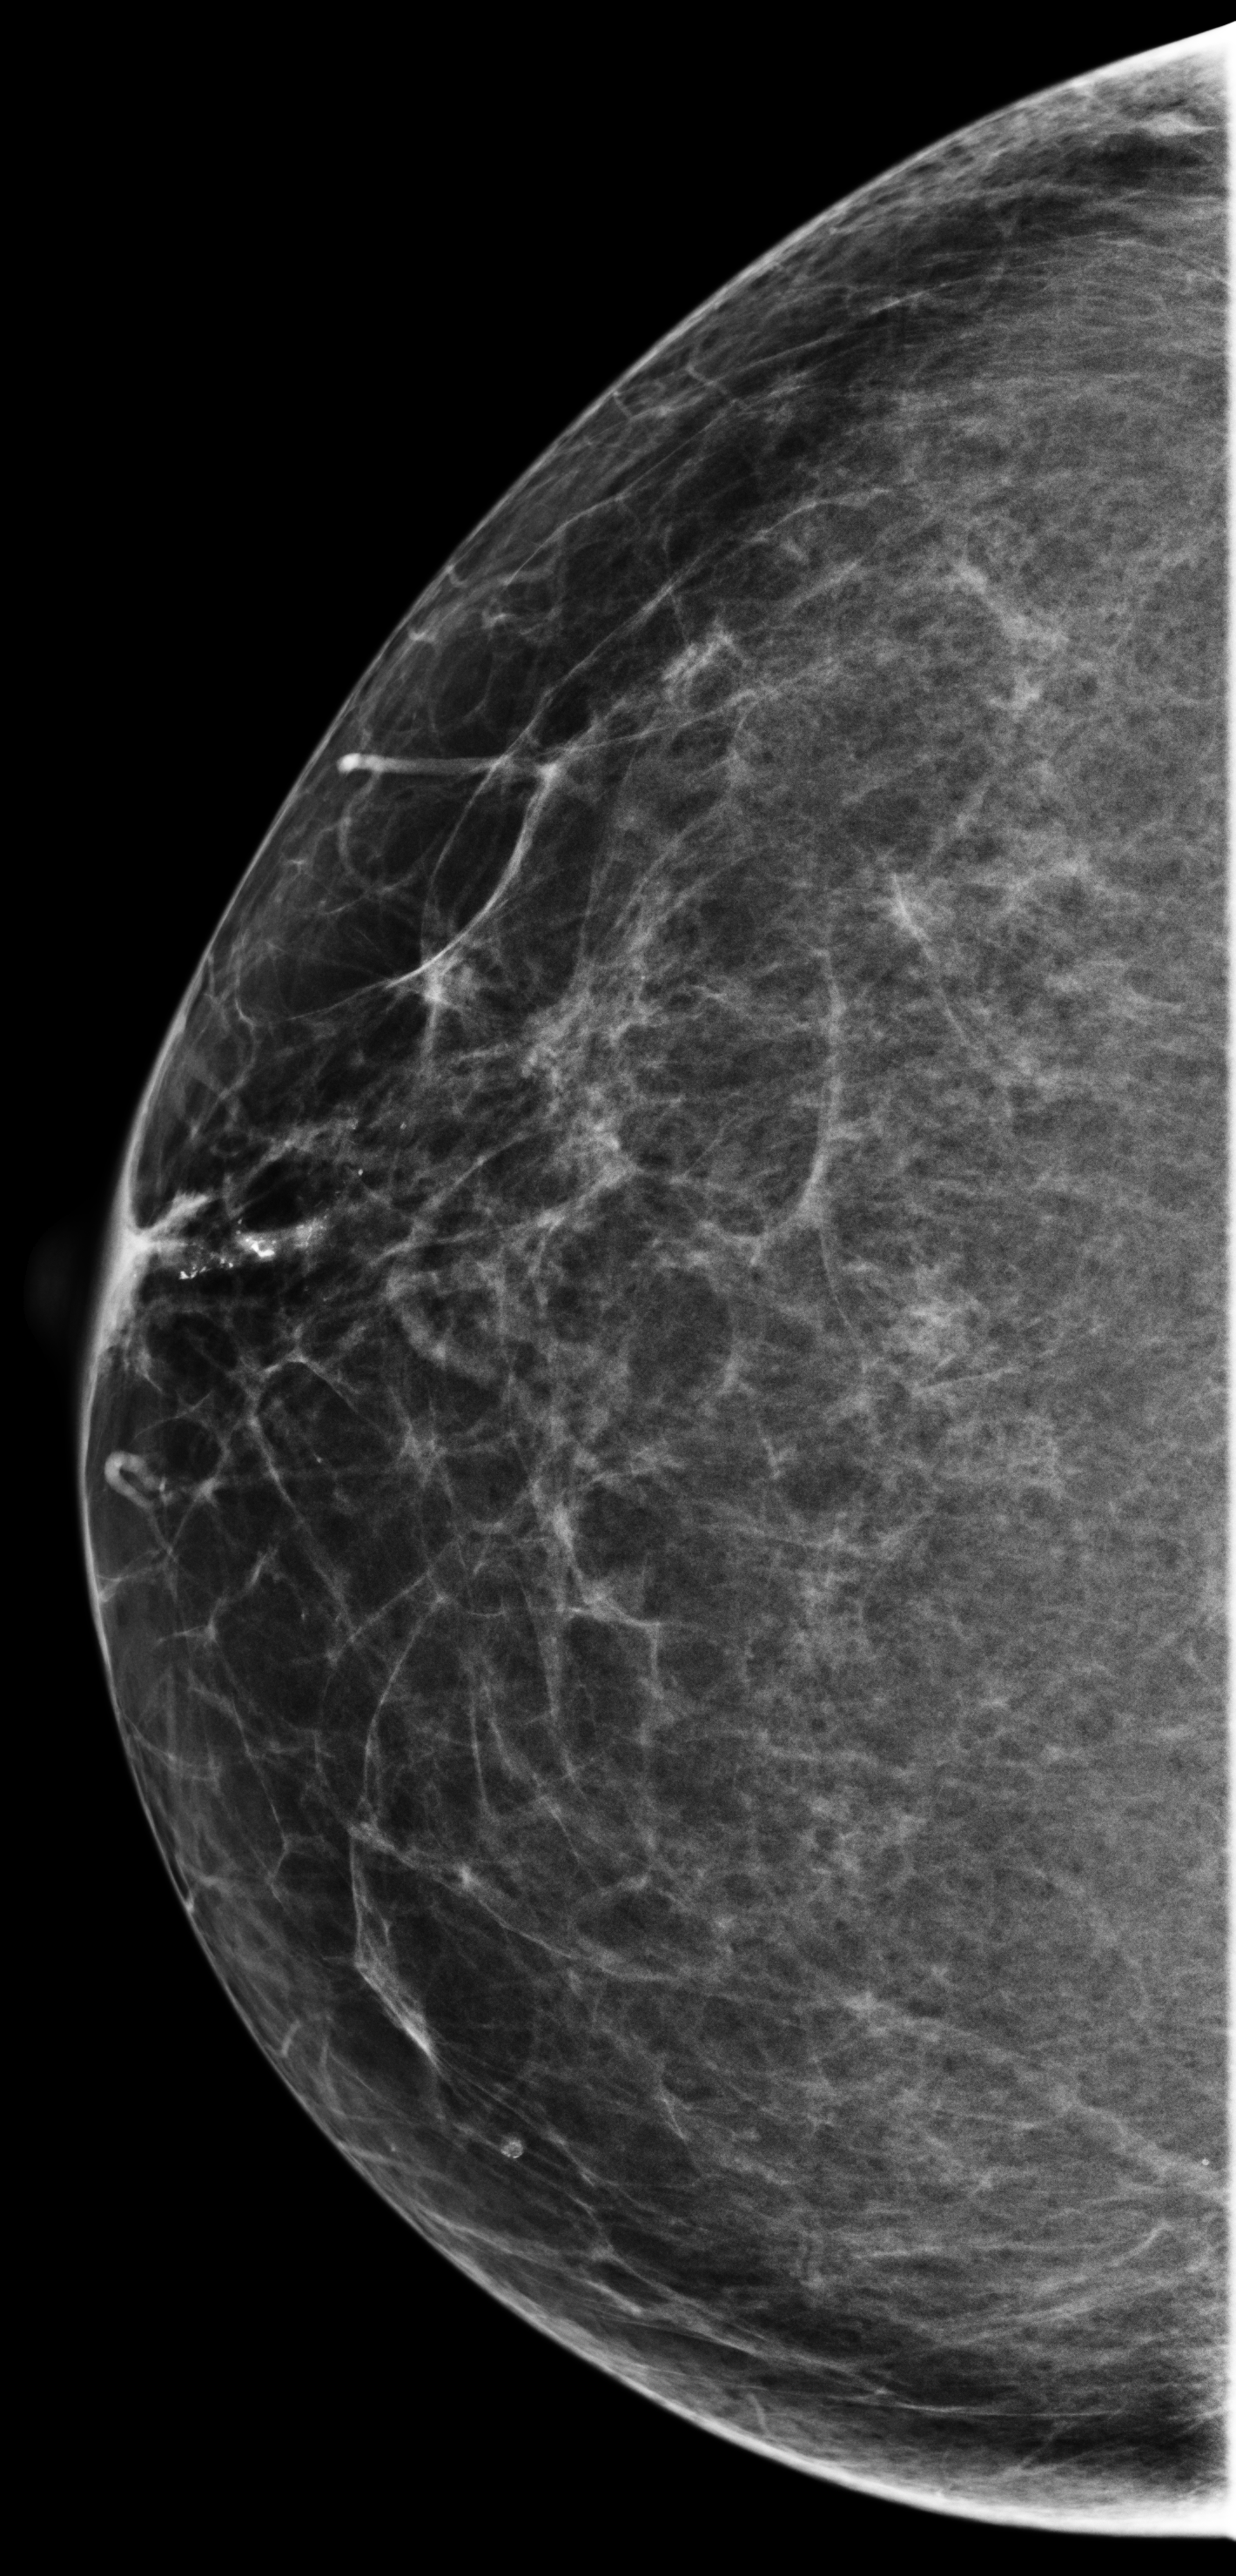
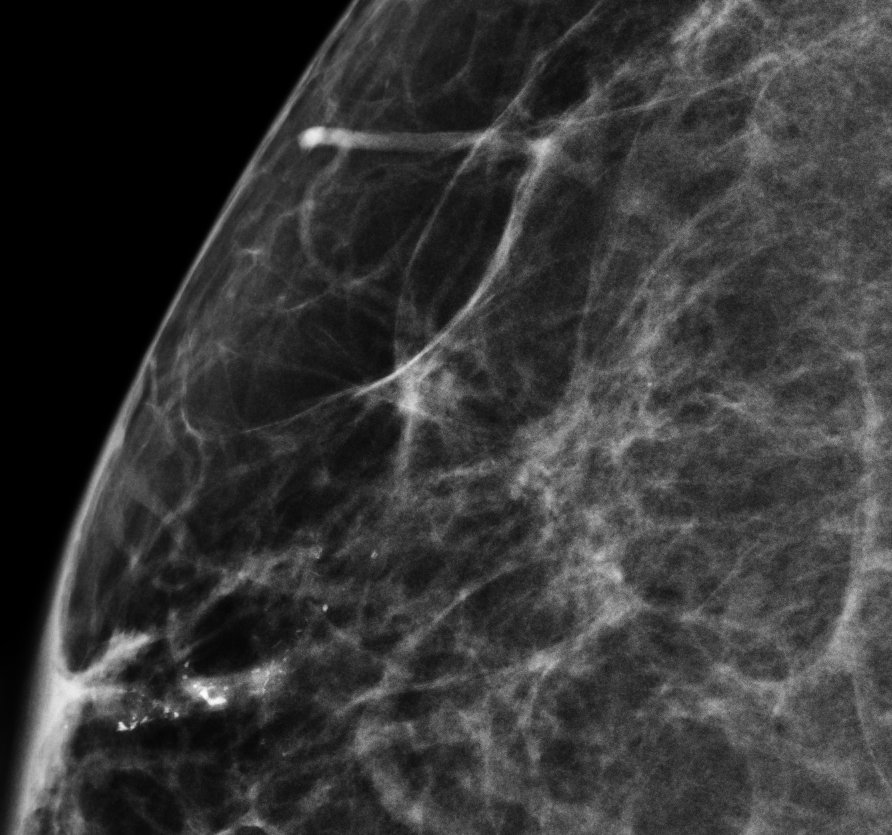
This is the craniocaudal view of the right breast.
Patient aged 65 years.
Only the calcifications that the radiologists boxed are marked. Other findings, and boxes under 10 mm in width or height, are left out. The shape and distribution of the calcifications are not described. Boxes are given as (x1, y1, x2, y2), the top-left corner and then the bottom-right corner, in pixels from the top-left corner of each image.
Marked microcalcifications in image 1: (134, 1094, 448, 1292)
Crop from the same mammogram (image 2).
Marked microcalcifications in image 2: (65, 518, 426, 746)